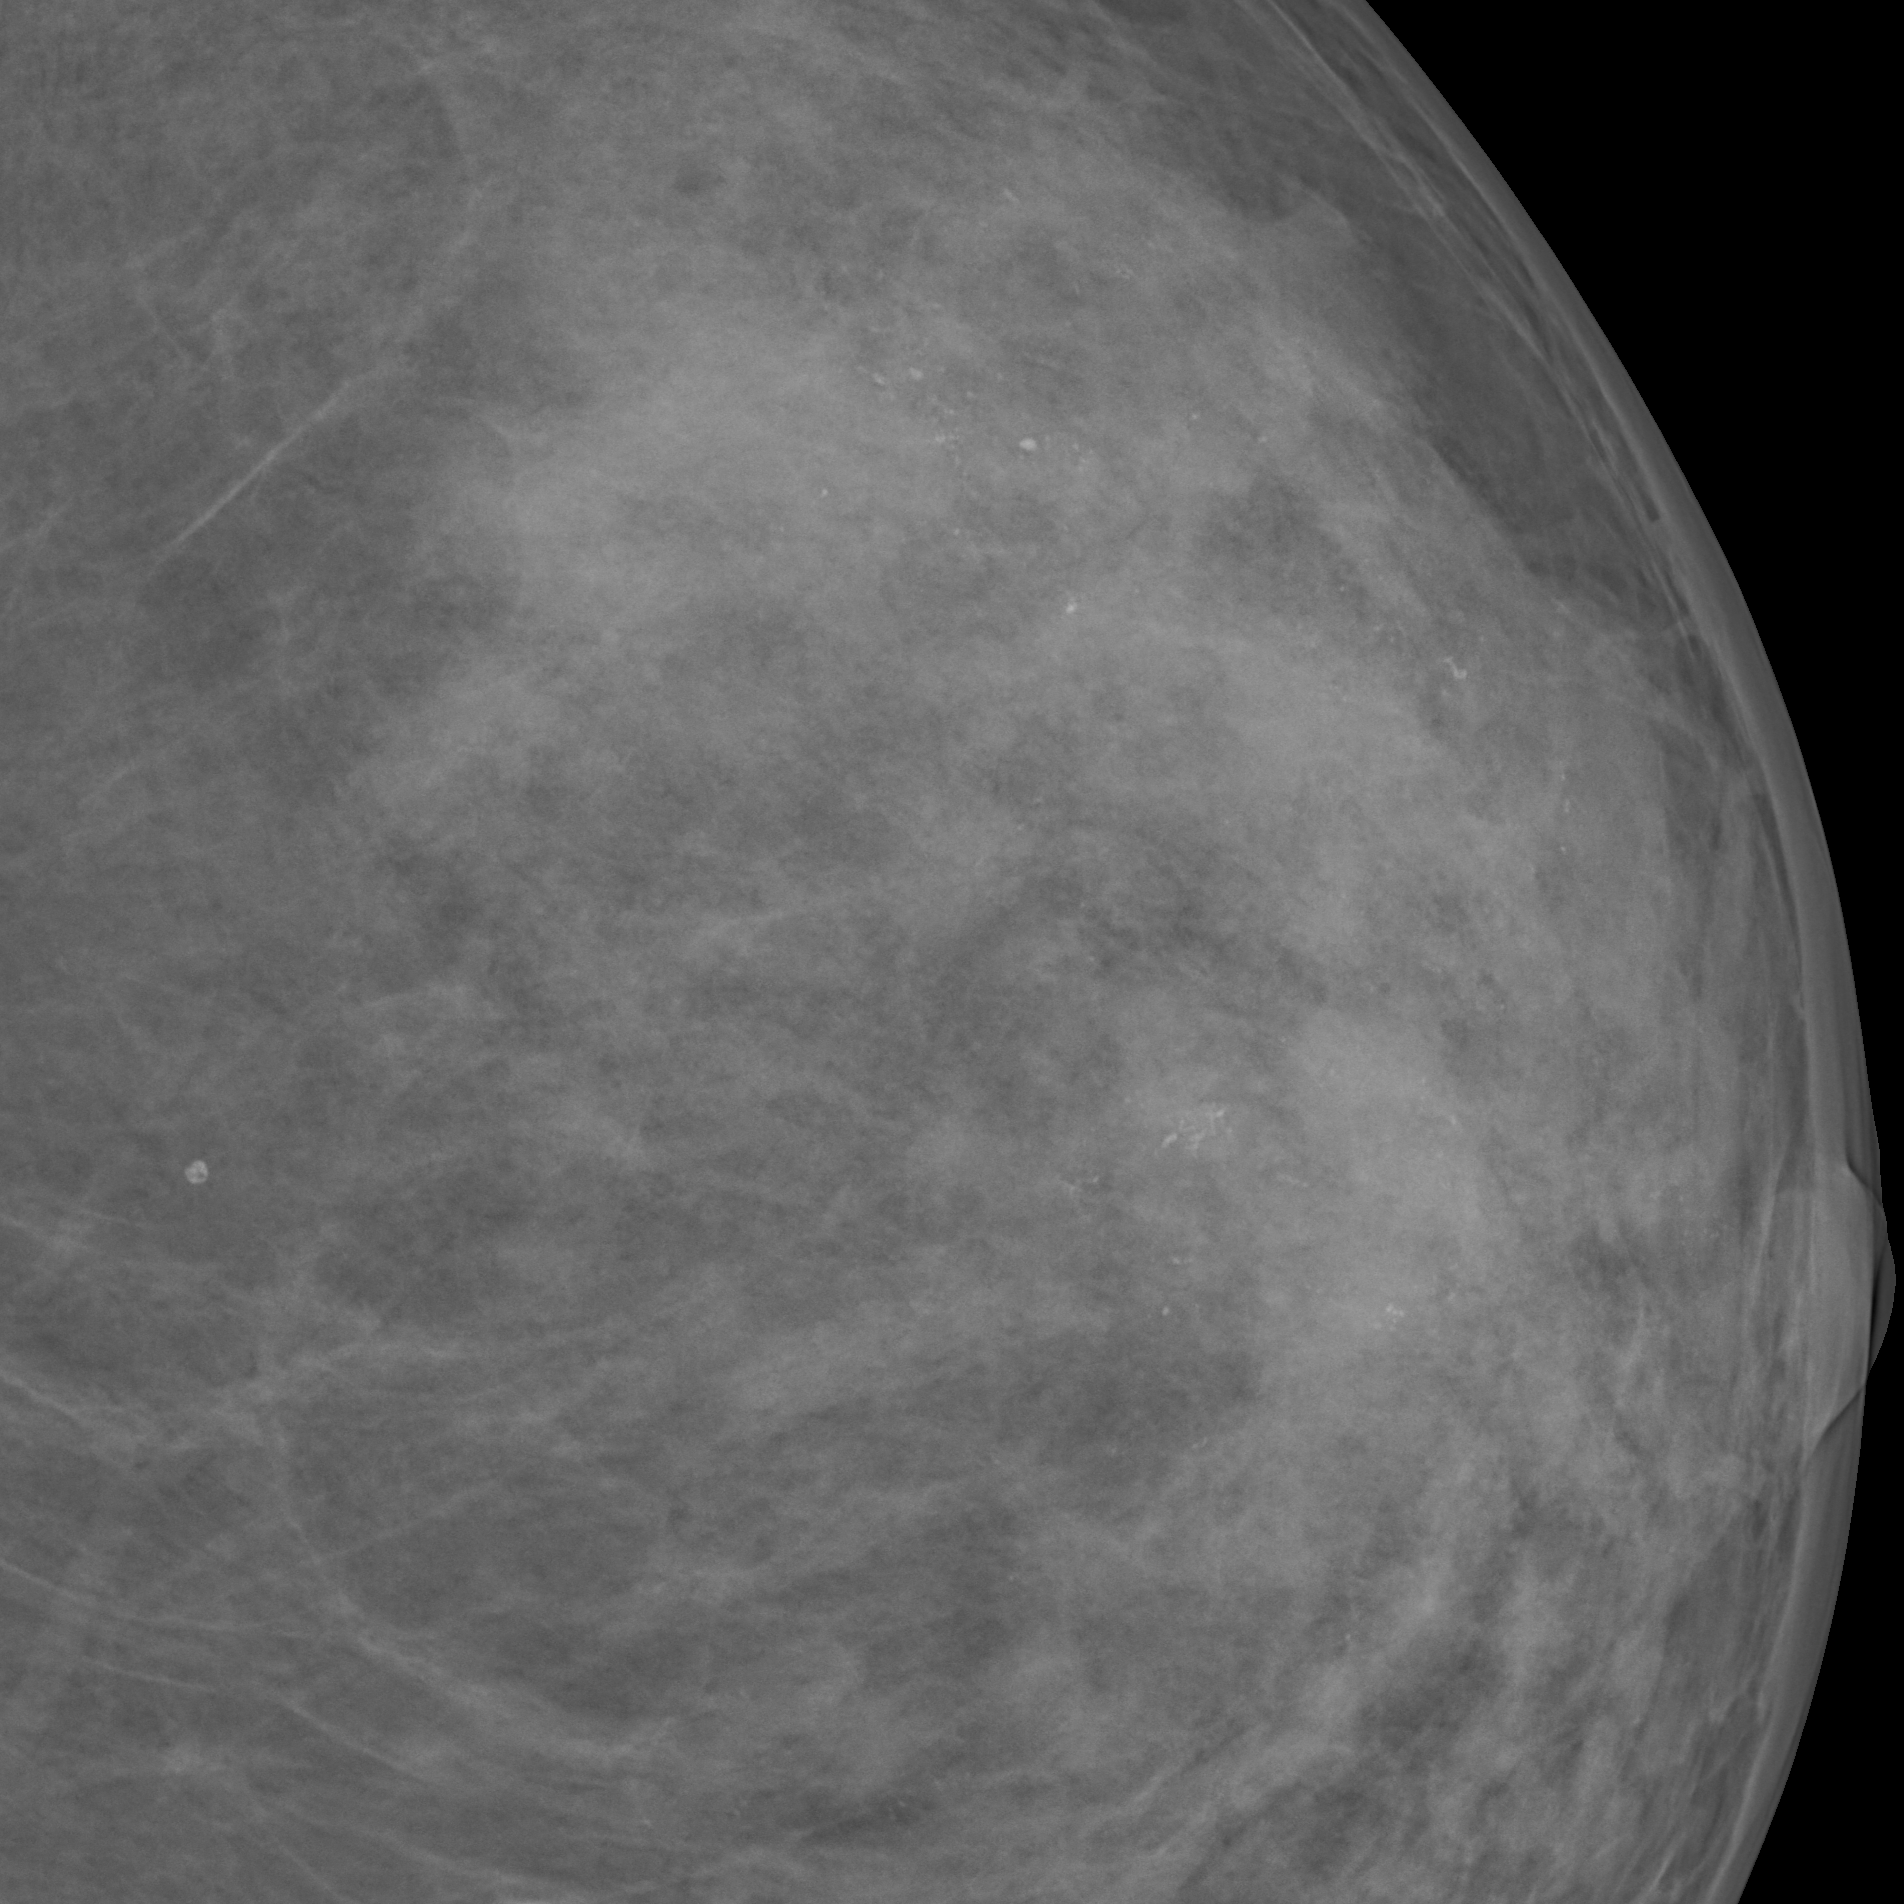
Close-up crop from a mammogram.
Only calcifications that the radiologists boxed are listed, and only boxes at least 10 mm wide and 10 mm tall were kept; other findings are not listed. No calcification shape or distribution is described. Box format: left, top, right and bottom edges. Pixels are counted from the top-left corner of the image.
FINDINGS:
Marked: calcifications, at {"left": 649, "top": 147, "right": 1664, "bottom": 1457}.